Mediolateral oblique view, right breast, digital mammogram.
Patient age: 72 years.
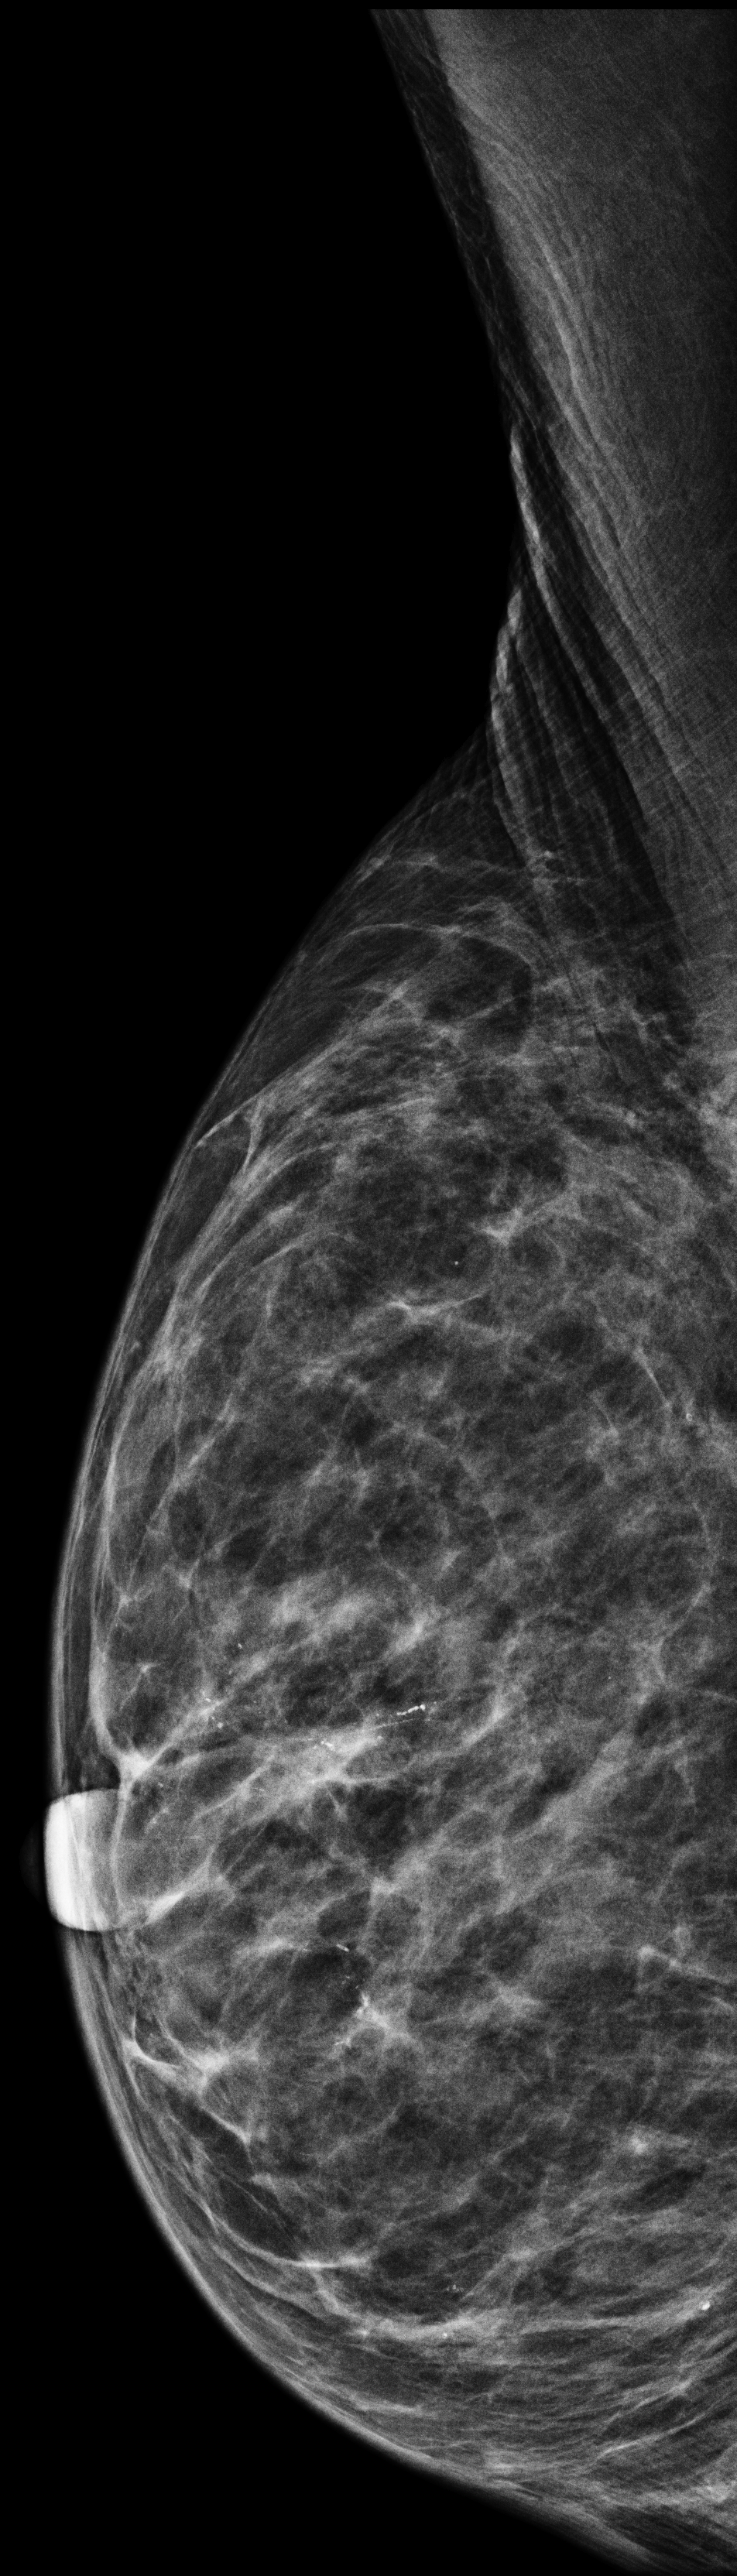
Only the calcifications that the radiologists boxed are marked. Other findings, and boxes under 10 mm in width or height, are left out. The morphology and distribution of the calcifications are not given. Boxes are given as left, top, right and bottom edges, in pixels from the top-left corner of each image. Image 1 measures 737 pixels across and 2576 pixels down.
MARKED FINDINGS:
The radiologists marked microcalcifications in image 1: (left=180, top=1606, right=456, bottom=1802) and (left=260, top=1917, right=437, bottom=2077).
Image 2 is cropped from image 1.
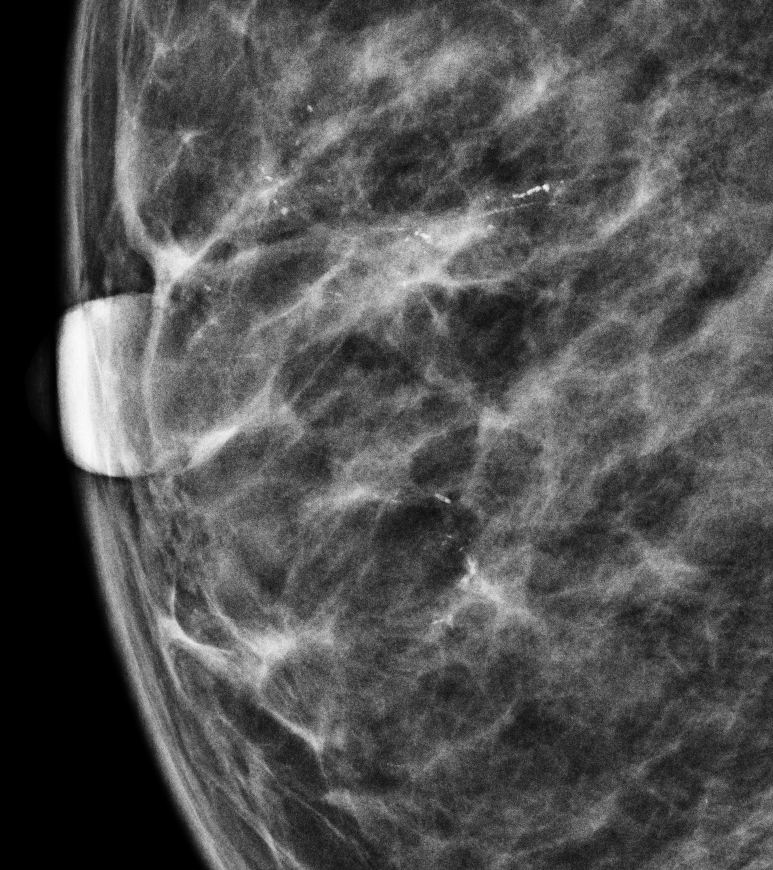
The radiologists marked microcalcifications in image 2: (left=233, top=57, right=589, bottom=310) and (left=336, top=459, right=564, bottom=665).